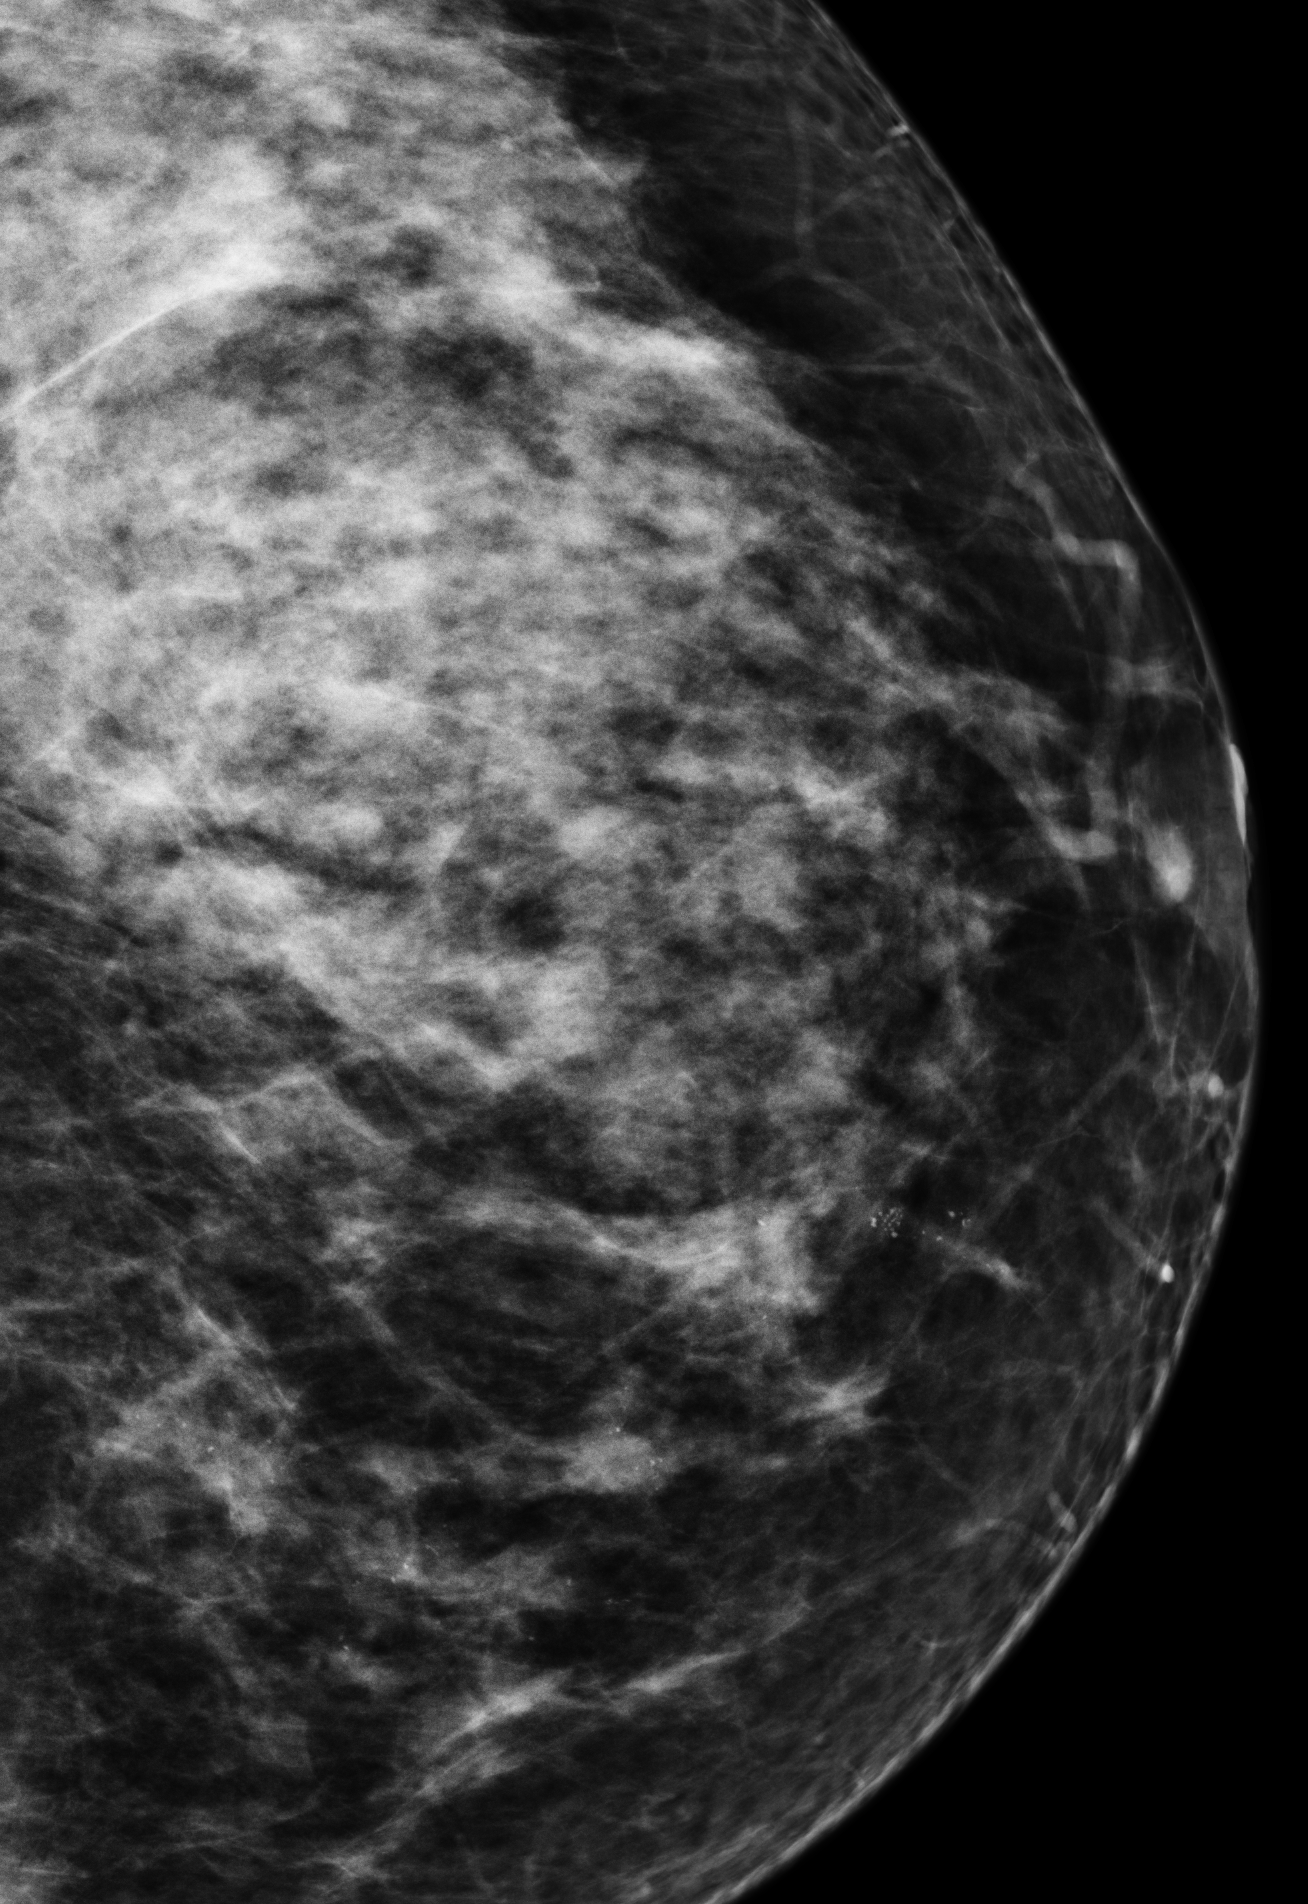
Part of a mammogram, cropped from the full view.
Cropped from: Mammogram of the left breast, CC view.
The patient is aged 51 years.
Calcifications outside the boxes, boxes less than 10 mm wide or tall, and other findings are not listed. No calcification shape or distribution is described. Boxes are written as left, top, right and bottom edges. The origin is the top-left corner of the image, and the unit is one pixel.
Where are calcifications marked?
Microcalcifications are marked (one box): {"left": 83, "top": 1177, "right": 1015, "bottom": 1667}.